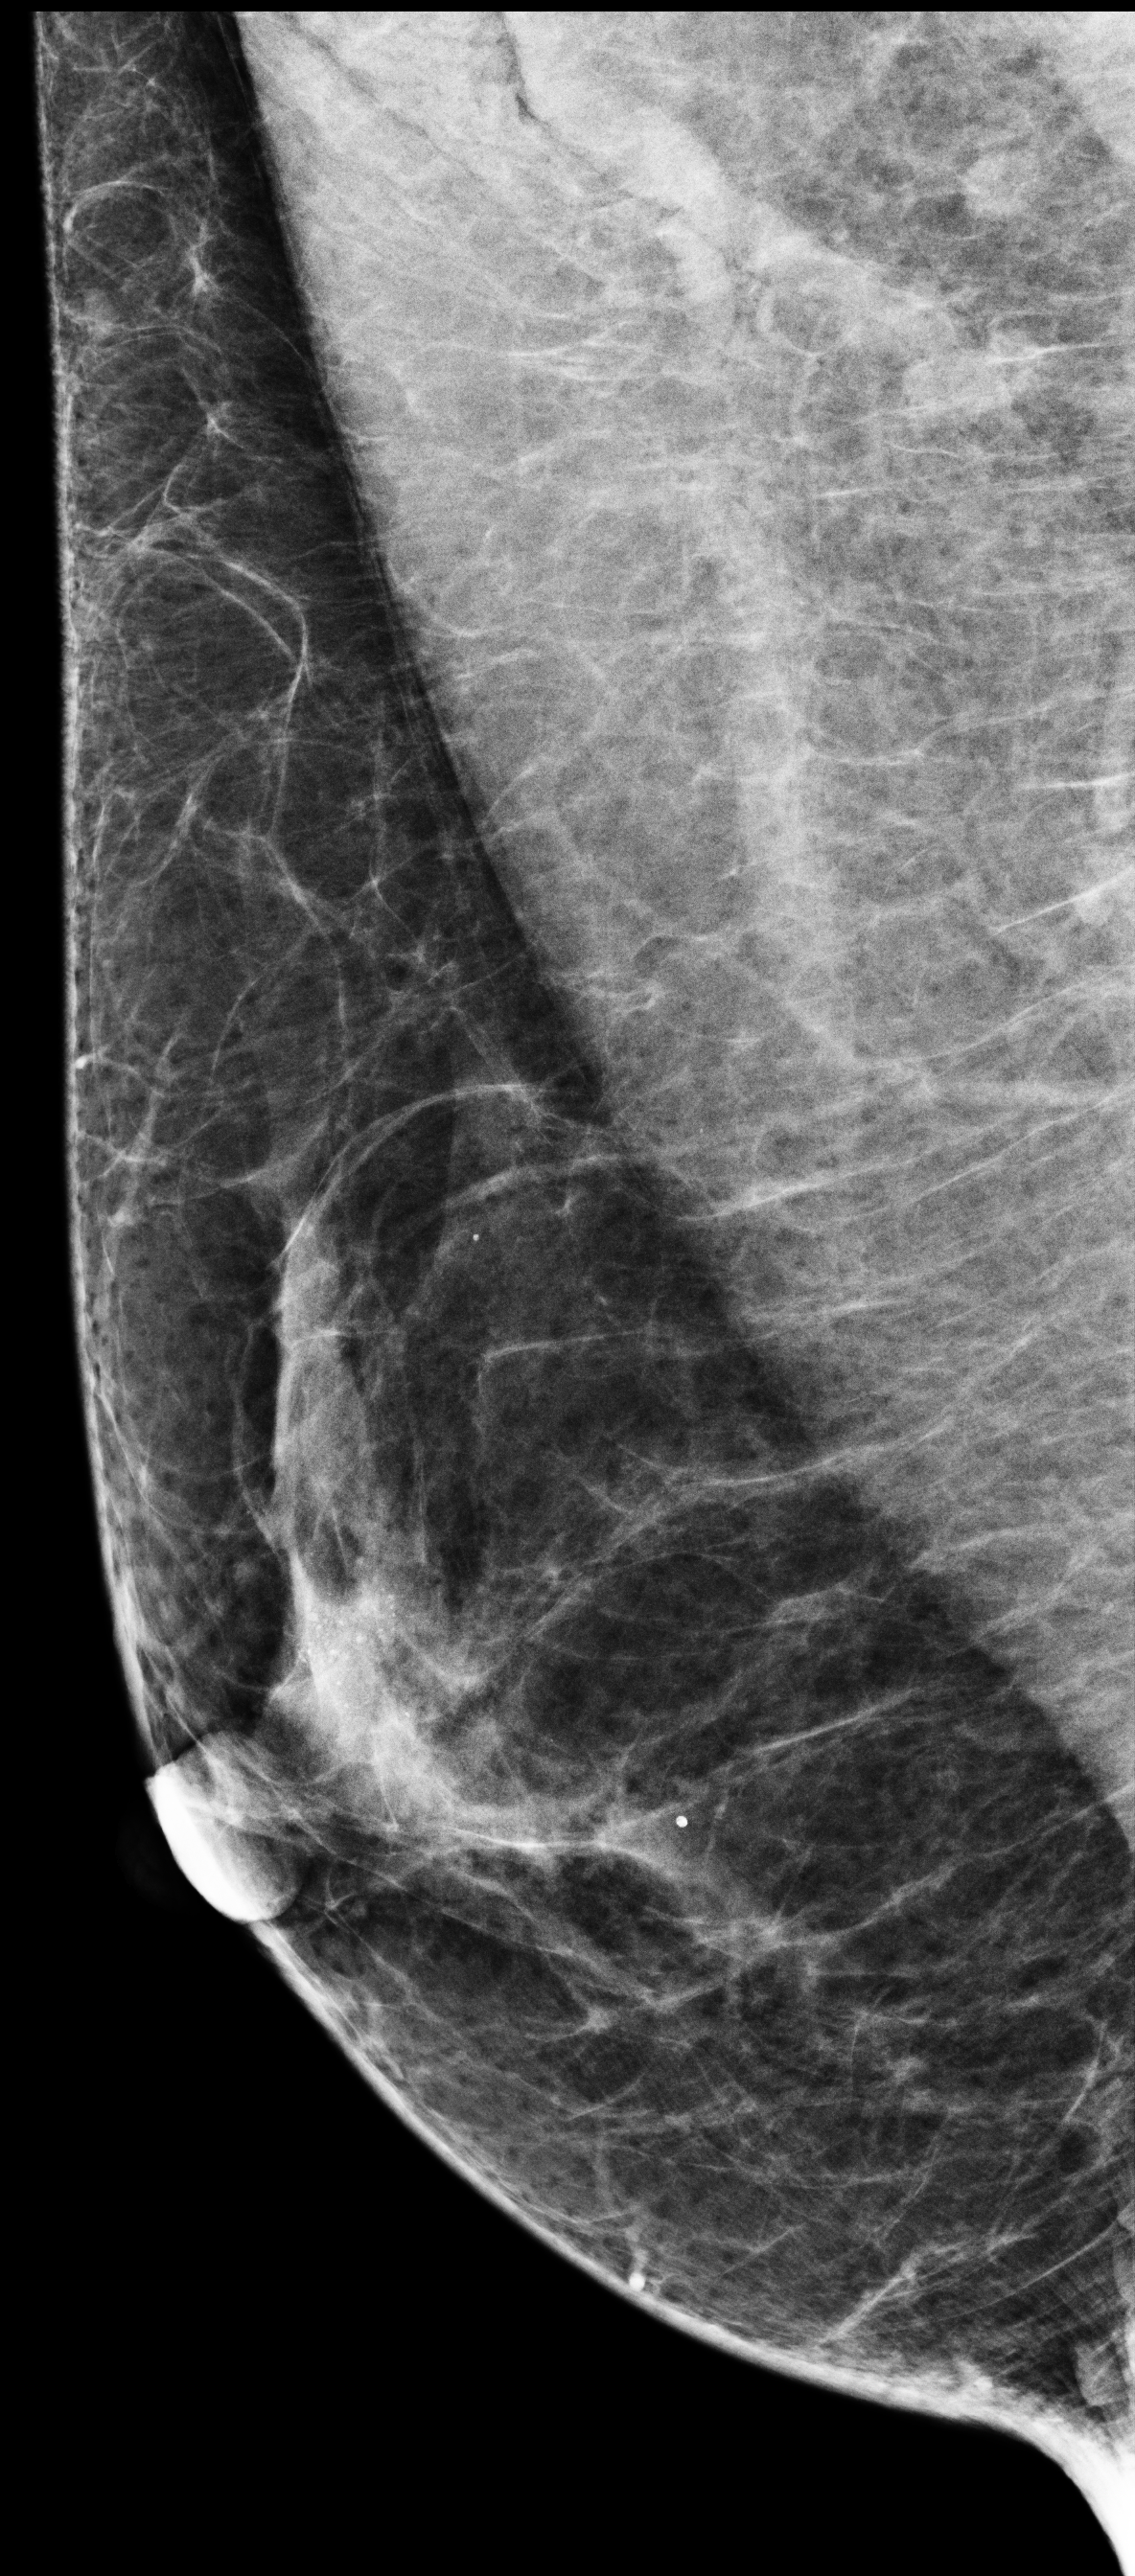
Right mediolateral oblique (MLO) mammogram.
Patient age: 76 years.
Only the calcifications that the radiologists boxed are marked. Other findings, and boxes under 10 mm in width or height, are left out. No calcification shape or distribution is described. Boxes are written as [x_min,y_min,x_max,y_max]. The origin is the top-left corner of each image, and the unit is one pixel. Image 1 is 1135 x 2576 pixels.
The radiologists marked microcalcifications in image 1: [295,1565,468,1721].
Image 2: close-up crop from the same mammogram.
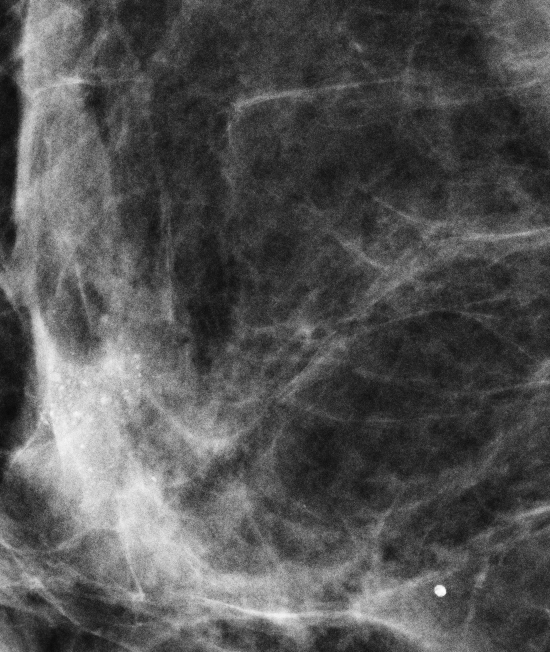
The marked calcifications lie within [37,323,217,486] in image 2.